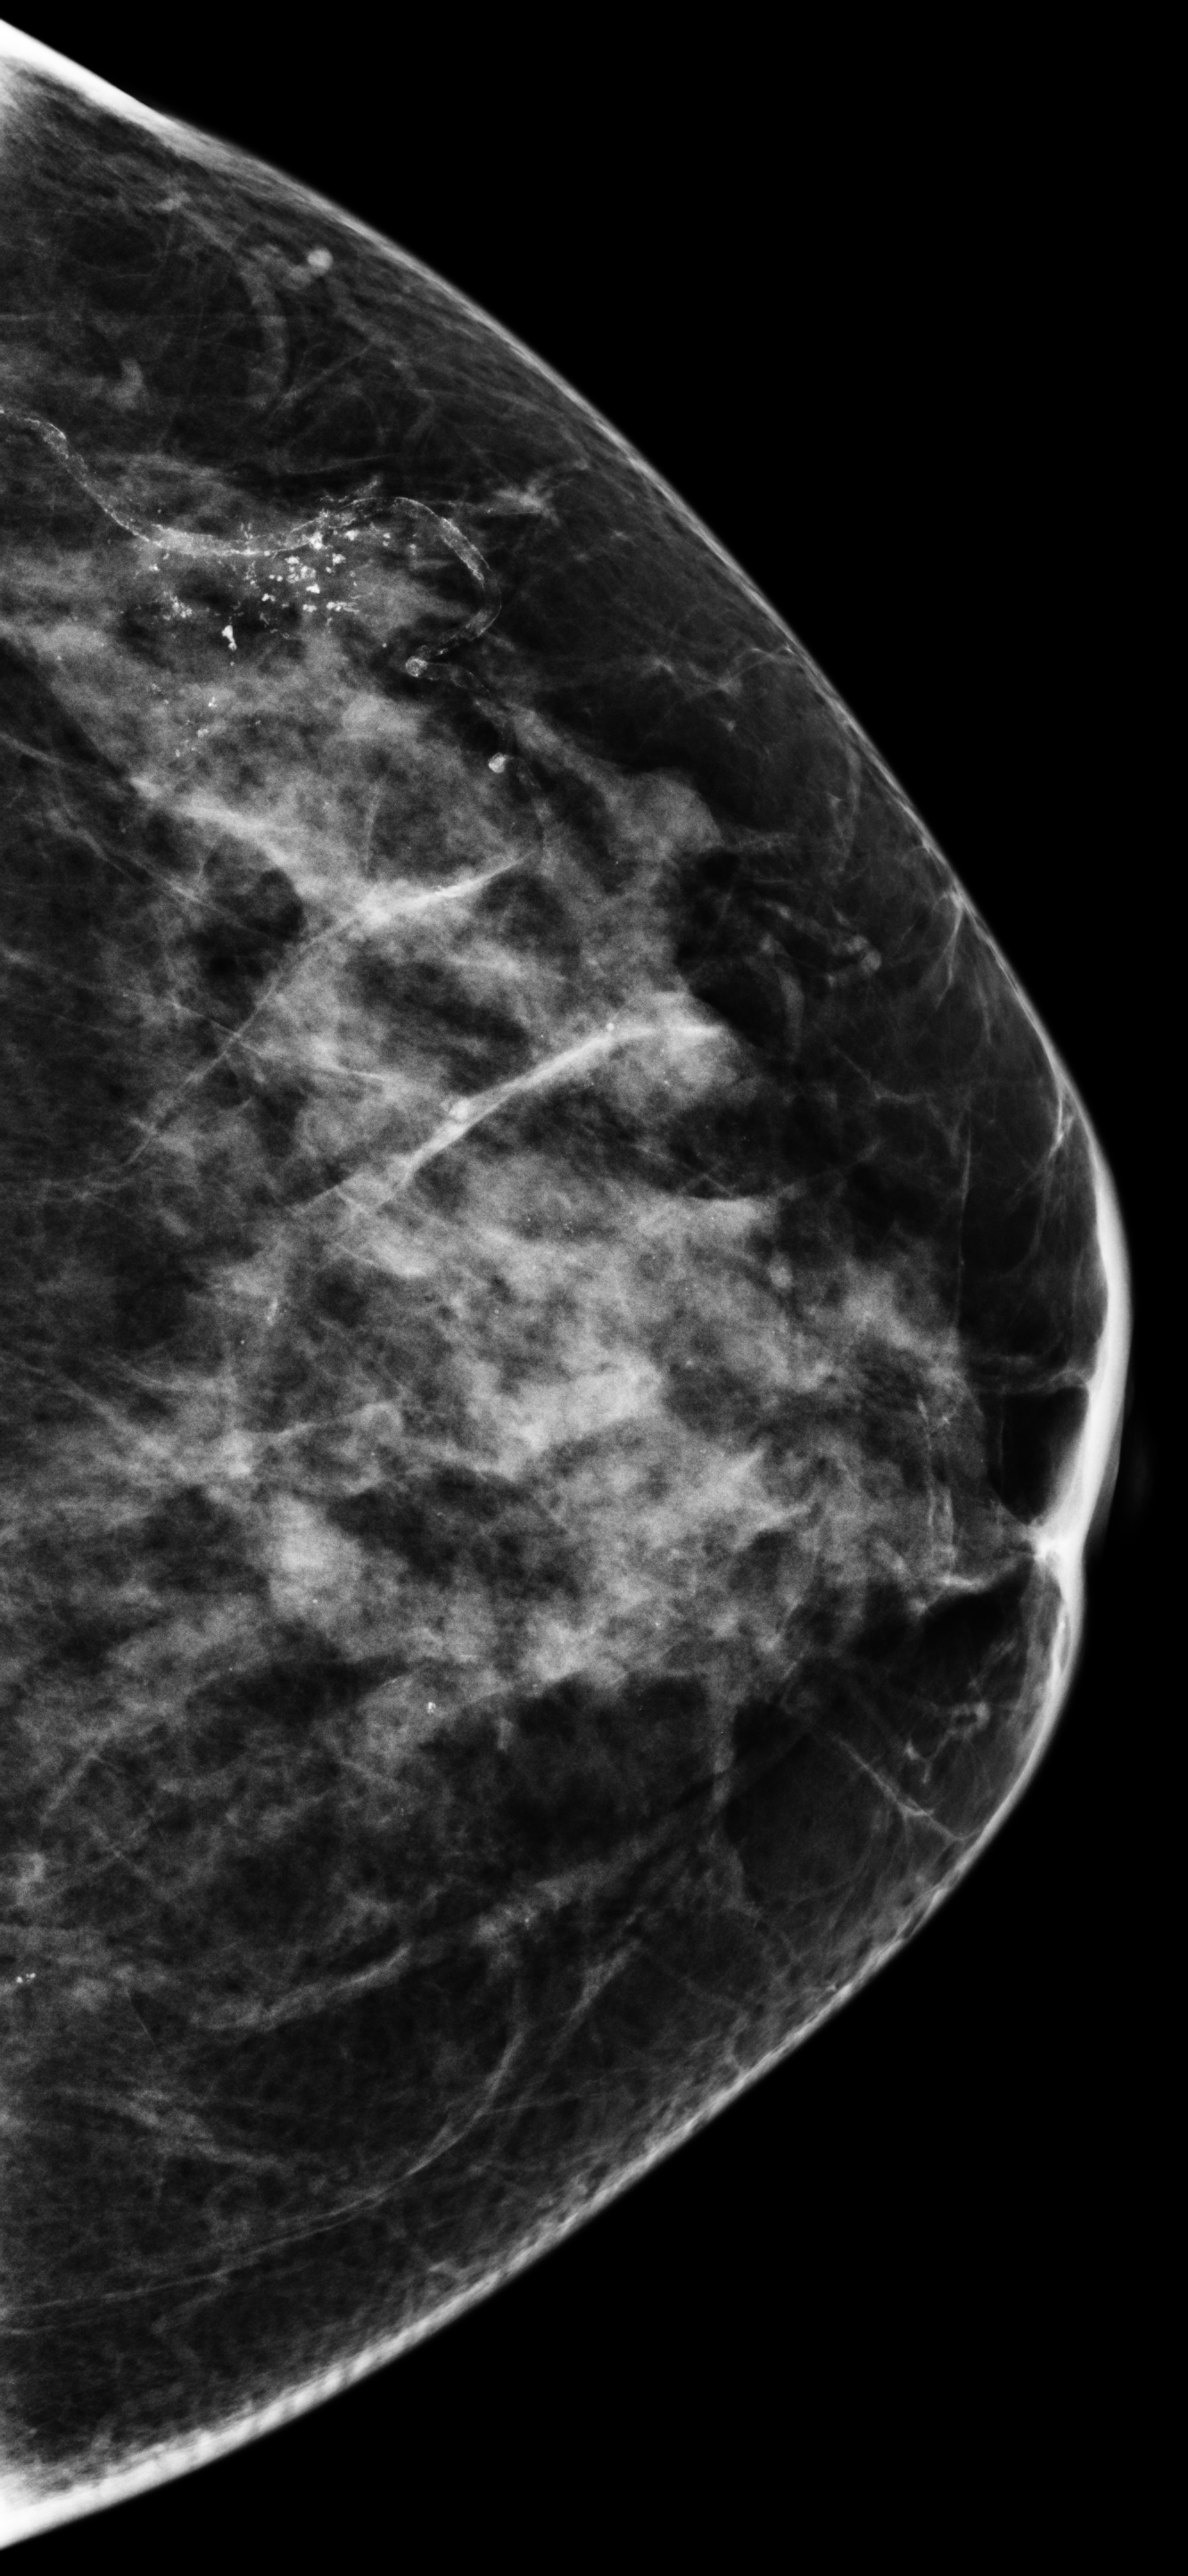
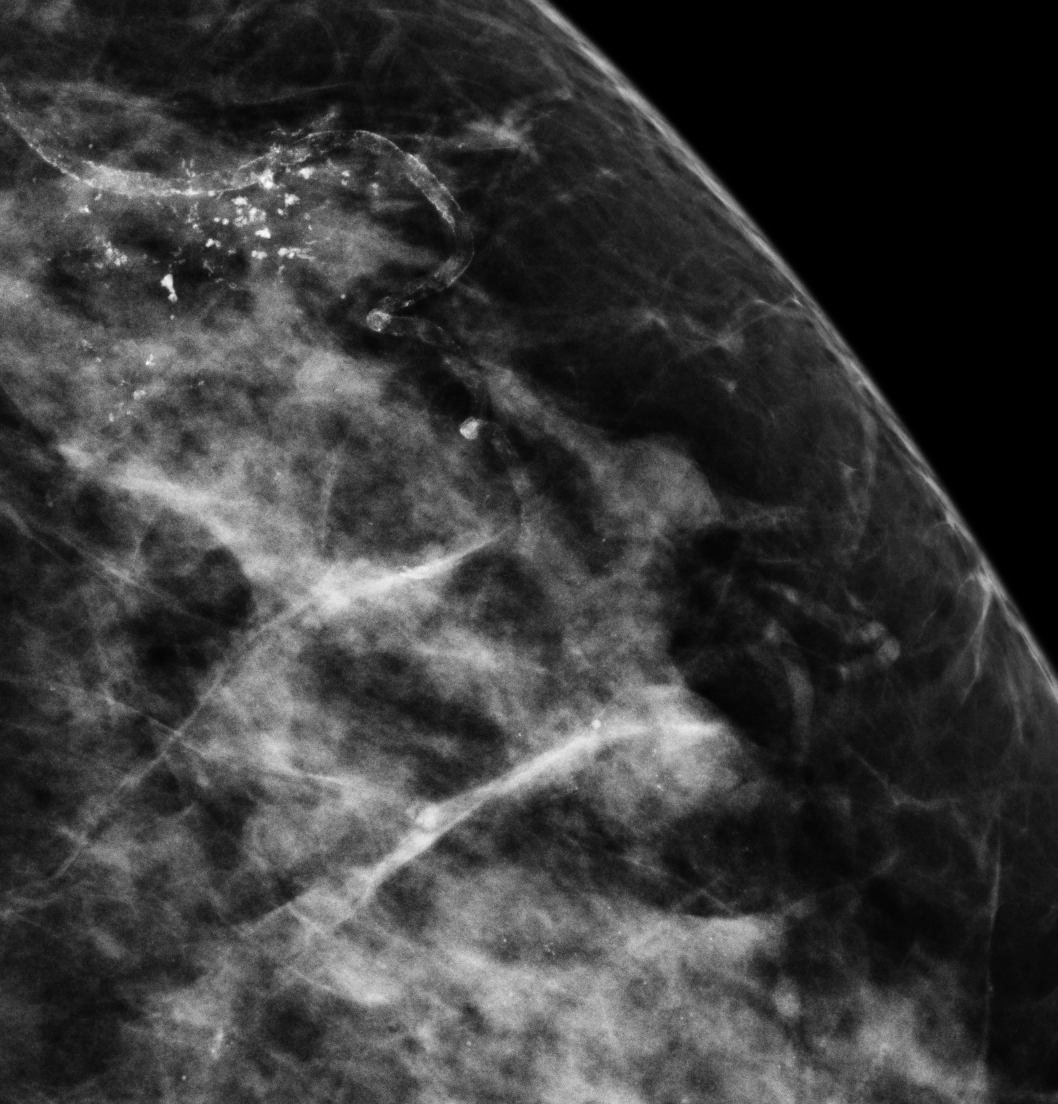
Digital mammography, left breast, CC projection.
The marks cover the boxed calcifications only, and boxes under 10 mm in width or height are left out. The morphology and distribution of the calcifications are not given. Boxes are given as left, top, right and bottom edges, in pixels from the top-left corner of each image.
In image 1, one box marks calcifications, at {"left": 115, "top": 491, "right": 497, "bottom": 753}.
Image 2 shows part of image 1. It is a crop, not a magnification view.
In image 2, one box marks calcifications, at {"left": 41, "top": 123, "right": 469, "bottom": 417}.